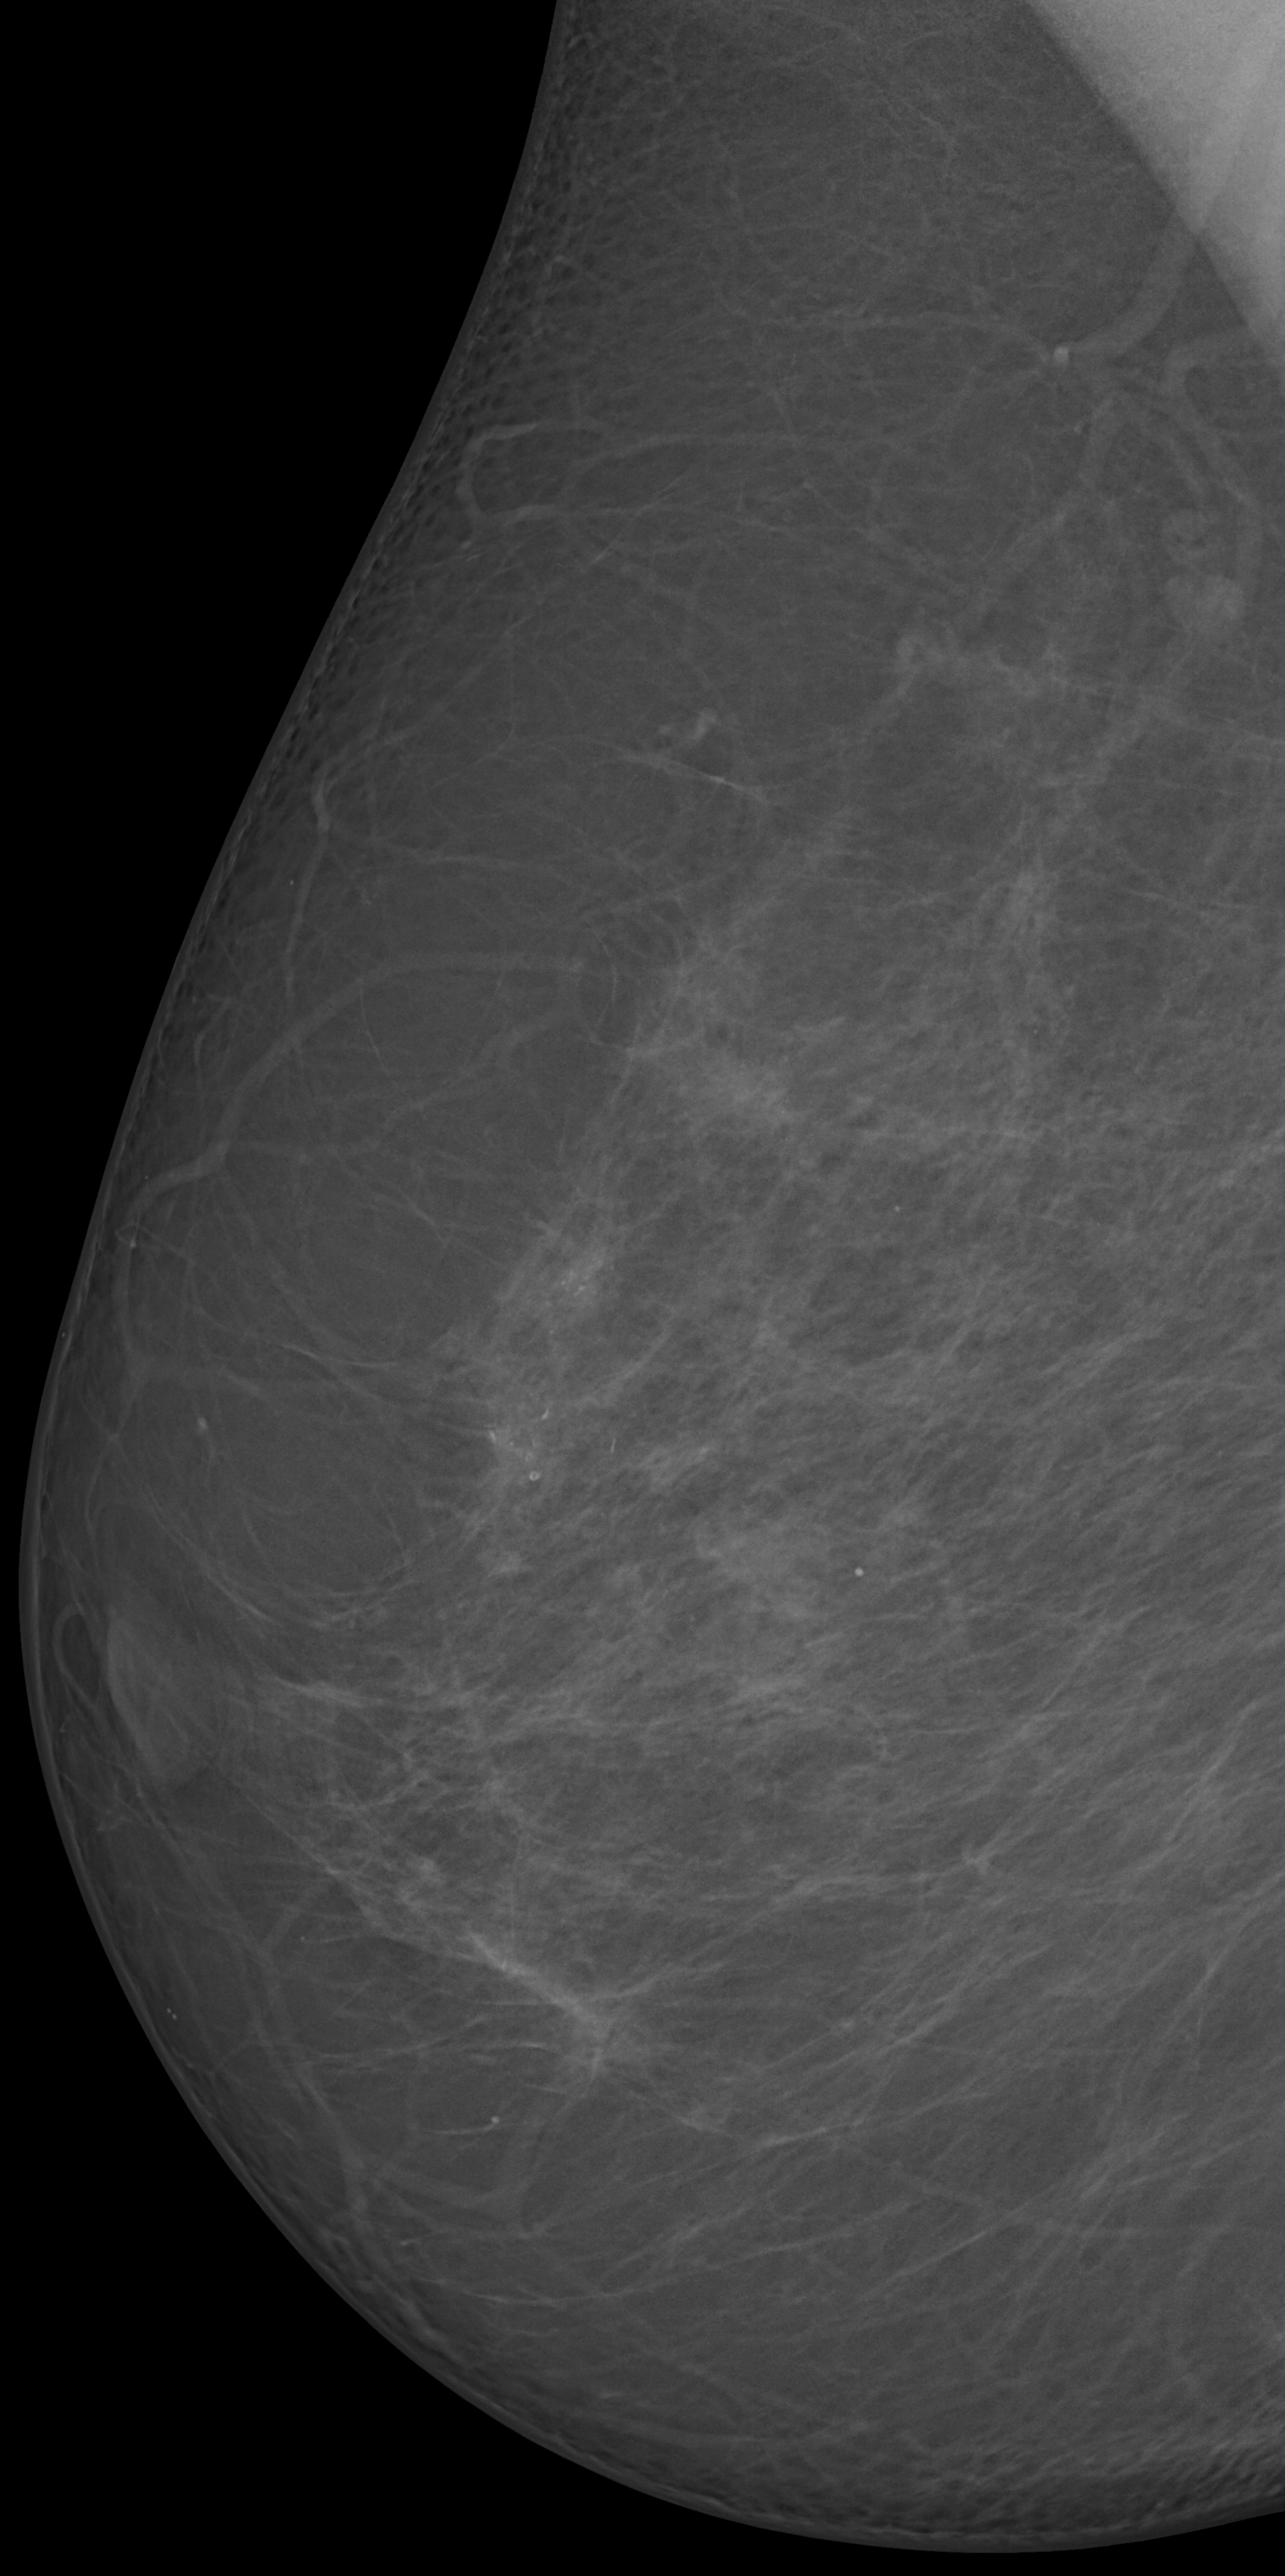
This is the MLO view of the right breast.
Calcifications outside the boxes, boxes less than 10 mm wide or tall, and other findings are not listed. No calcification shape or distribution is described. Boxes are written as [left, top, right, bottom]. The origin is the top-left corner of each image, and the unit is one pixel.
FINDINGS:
Calcifications are marked in image 1 (one box): [474, 1258, 601, 1501].
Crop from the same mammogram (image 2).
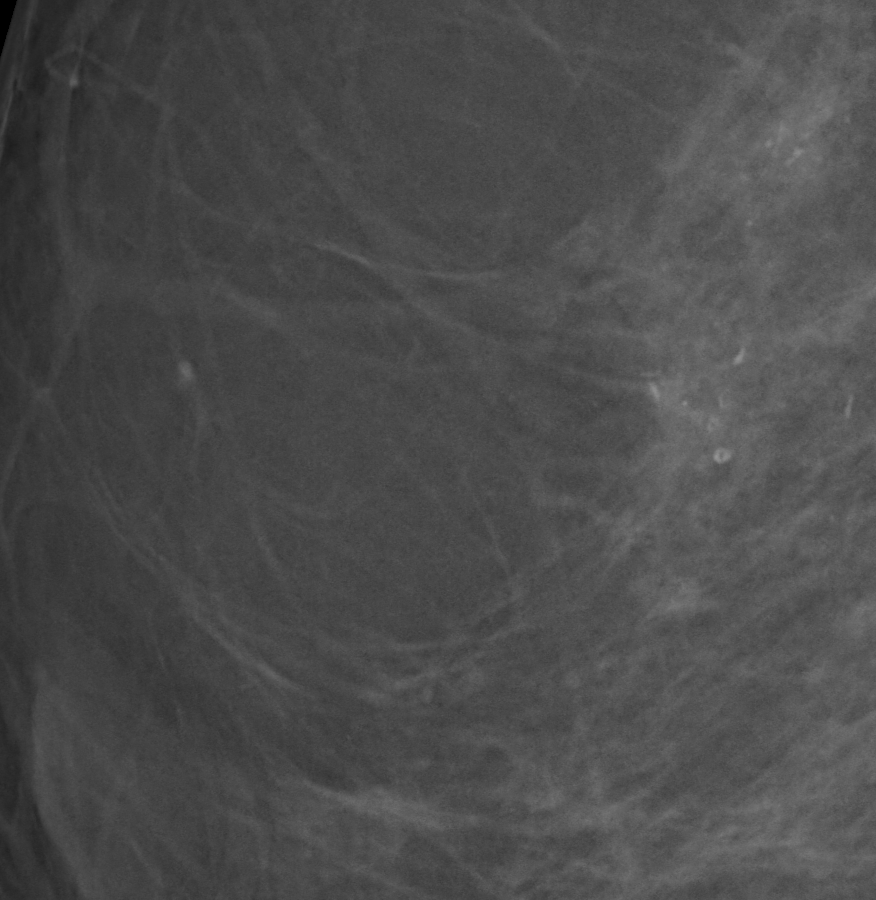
In image 2, the box around the marked calcifications lies at [624, 103, 830, 496].